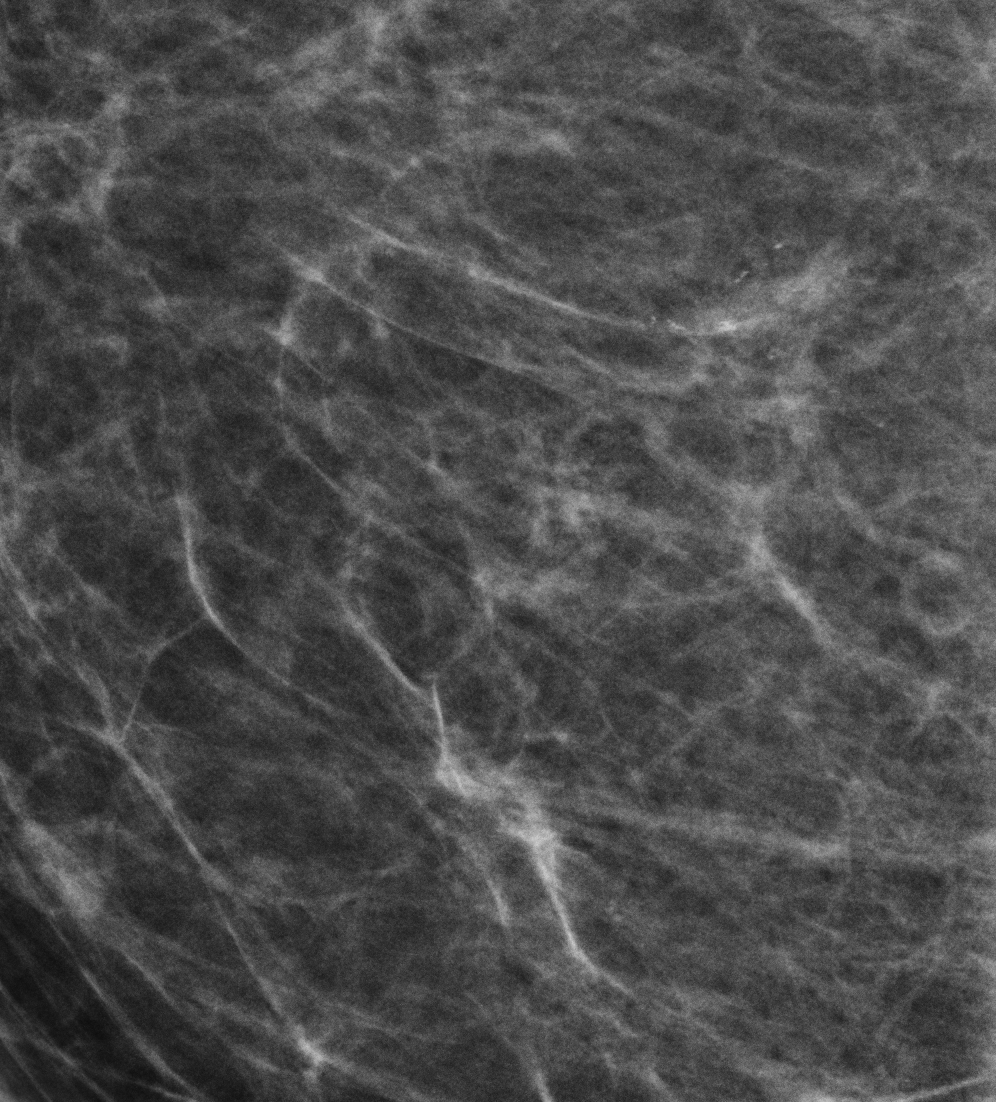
This image is cropped from a mammogram.
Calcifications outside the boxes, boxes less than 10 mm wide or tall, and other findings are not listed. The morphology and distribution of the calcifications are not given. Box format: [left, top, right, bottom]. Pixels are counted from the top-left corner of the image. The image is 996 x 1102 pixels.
In the image, one box marks calcifications, at [649, 226, 941, 444].